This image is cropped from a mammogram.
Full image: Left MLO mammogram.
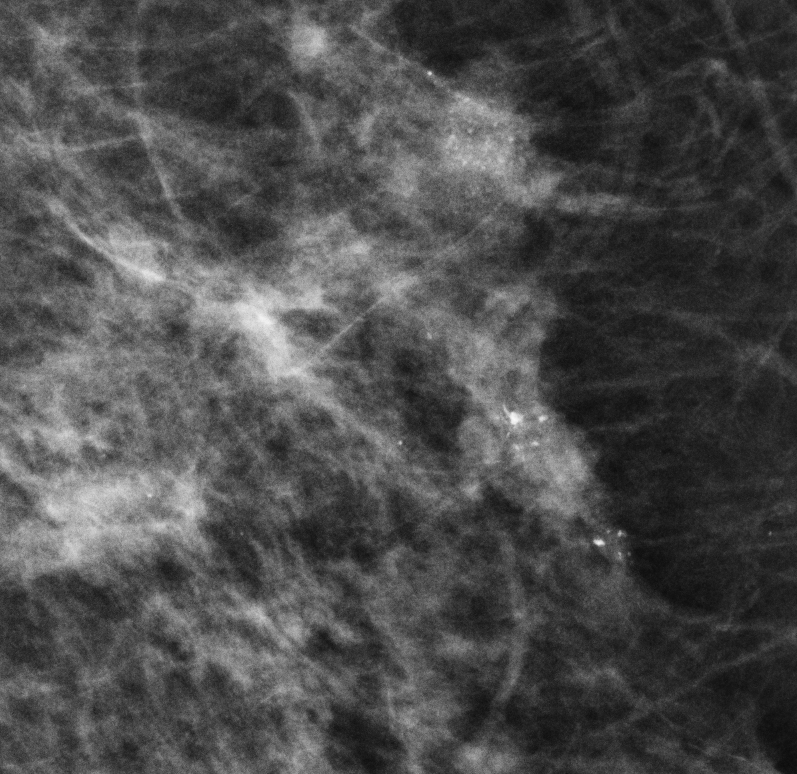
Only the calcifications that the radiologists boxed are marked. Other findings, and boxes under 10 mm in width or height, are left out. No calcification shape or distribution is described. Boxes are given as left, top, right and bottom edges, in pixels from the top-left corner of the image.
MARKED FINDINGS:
In the image, two boxes mark microcalcifications, at (left=399, top=32, right=575, bottom=228) and (left=419, top=334, right=656, bottom=583).